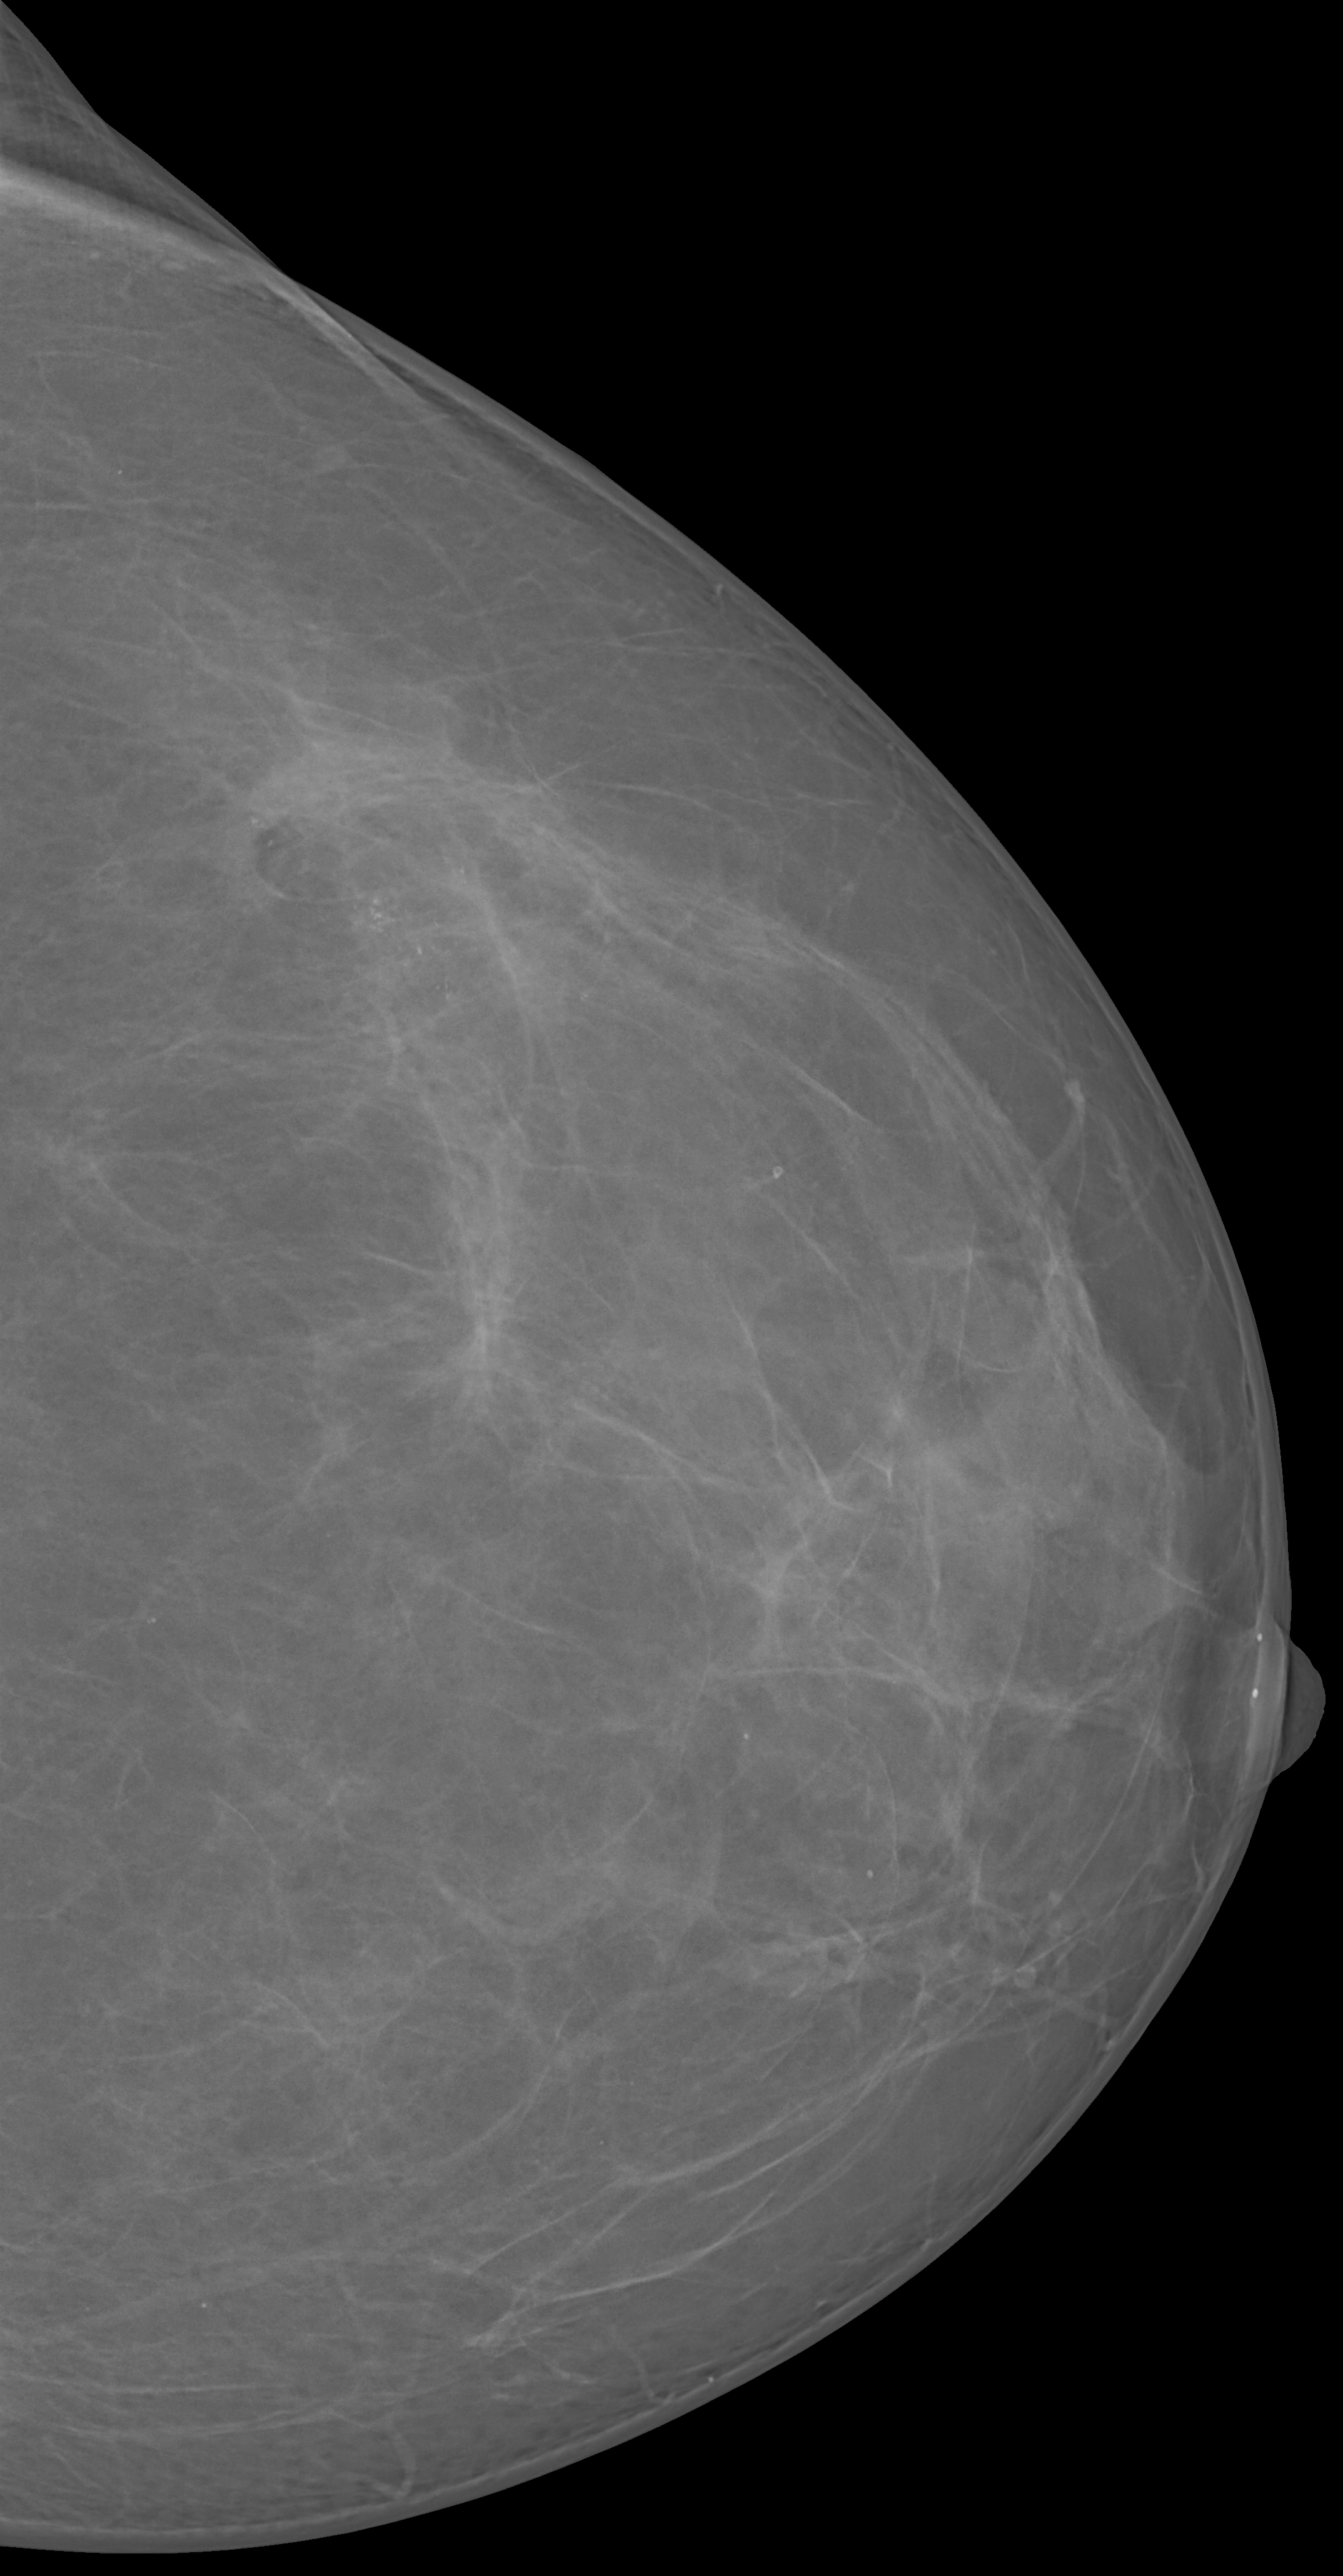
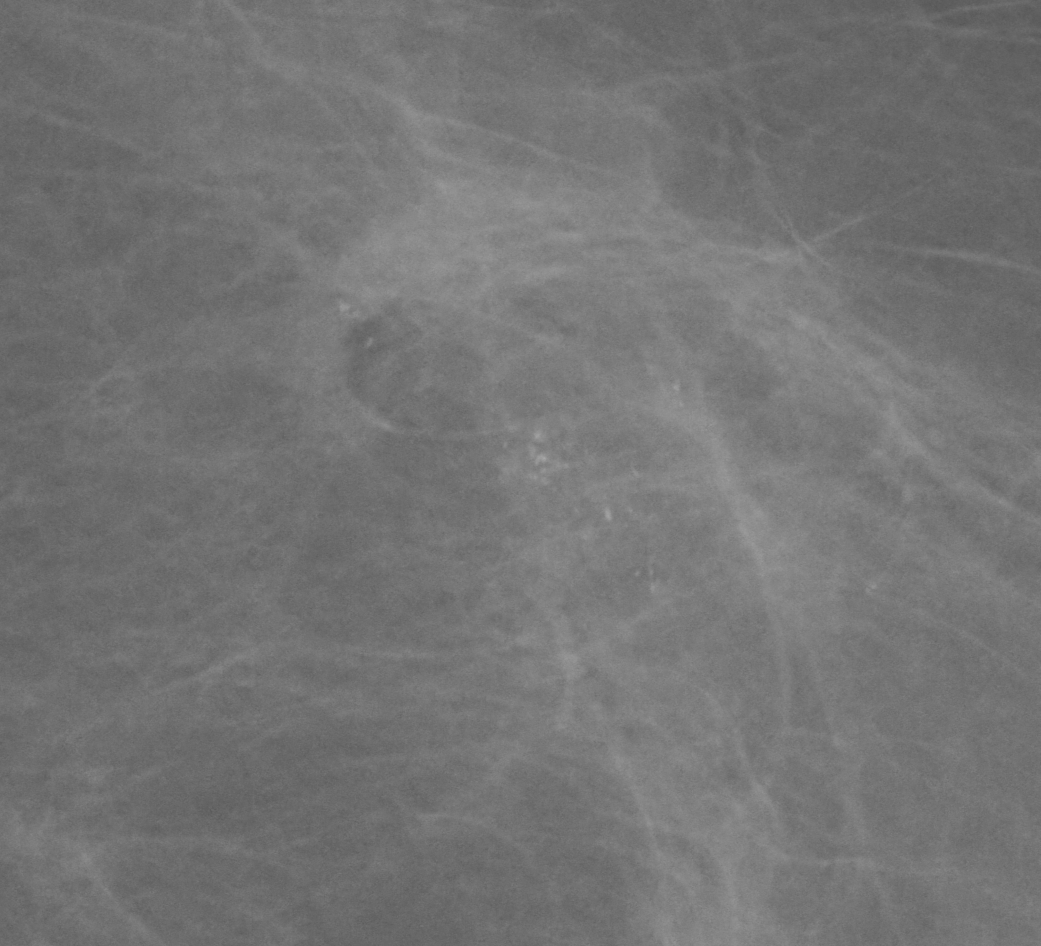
Mammogram of the left breast, craniocaudal (CC) view.
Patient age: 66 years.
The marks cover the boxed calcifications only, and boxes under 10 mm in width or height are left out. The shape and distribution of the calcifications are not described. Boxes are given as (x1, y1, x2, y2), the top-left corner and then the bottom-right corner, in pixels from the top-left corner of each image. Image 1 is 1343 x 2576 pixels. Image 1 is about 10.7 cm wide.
In image 1, one box marks calcifications, at (209, 781, 483, 1025).
The box measures about 22 x 20 mm (width x height).
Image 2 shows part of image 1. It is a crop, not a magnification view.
In image 2, the box around the marked calcifications lies at (271, 243, 710, 634).